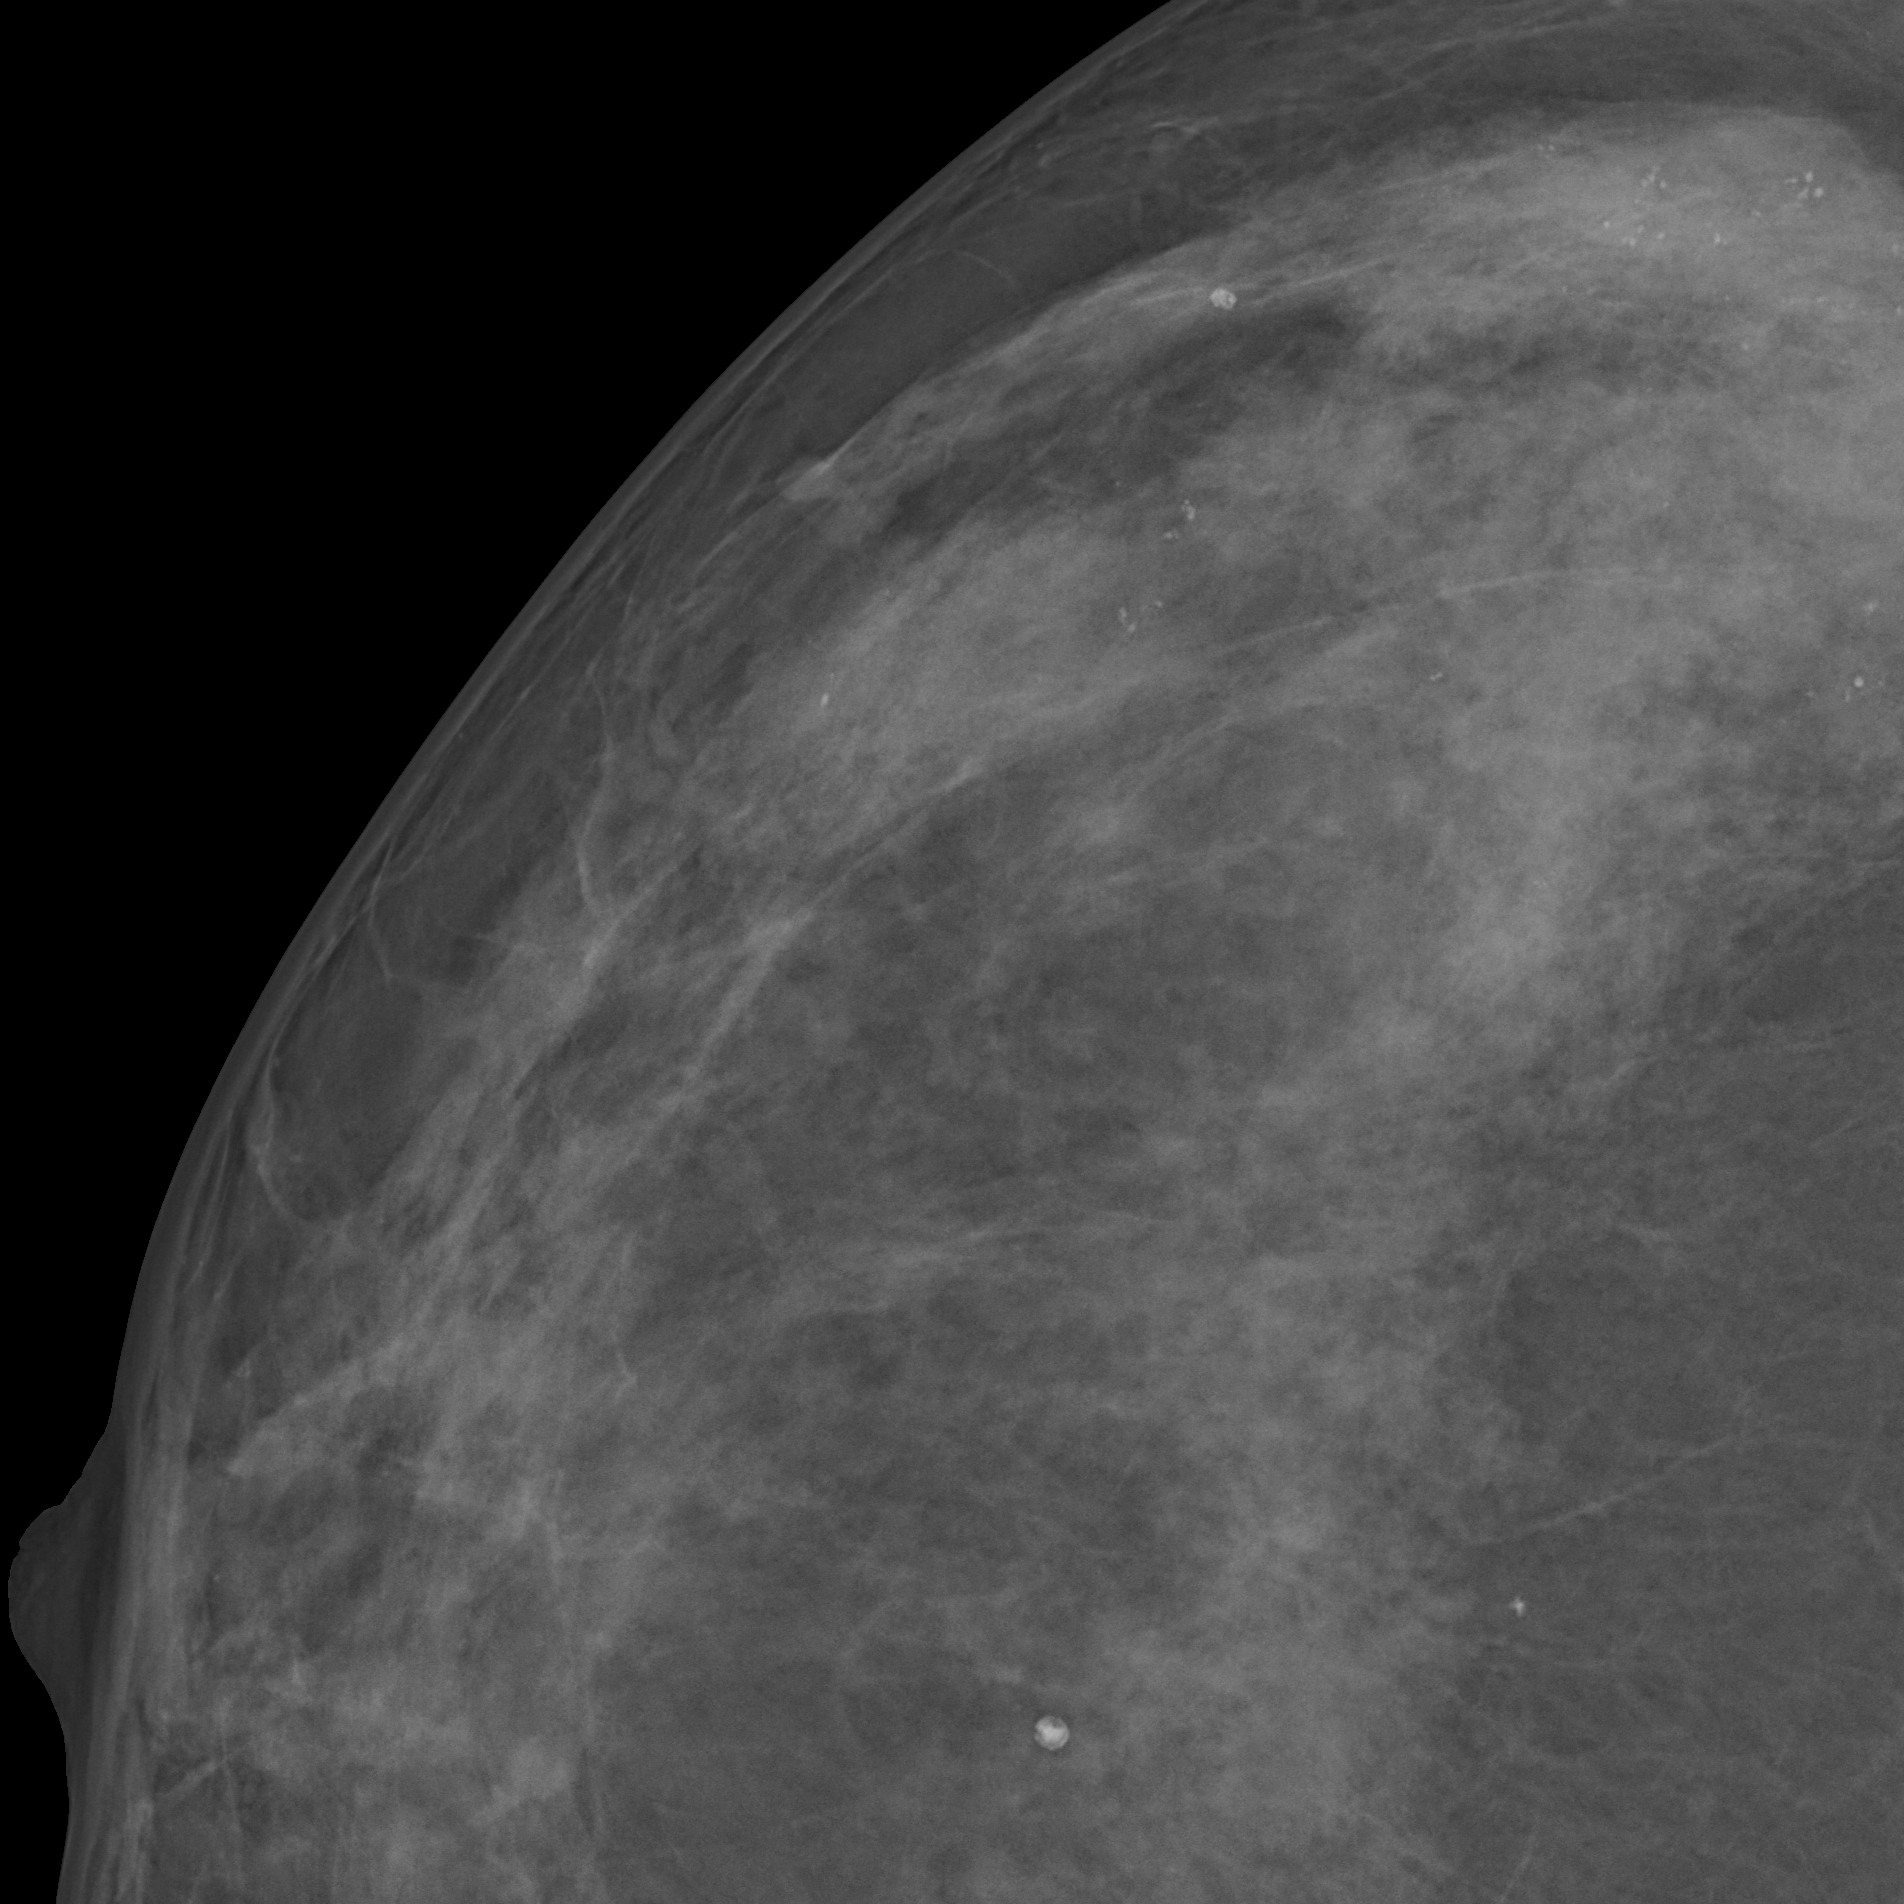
This image is cropped from a mammogram.
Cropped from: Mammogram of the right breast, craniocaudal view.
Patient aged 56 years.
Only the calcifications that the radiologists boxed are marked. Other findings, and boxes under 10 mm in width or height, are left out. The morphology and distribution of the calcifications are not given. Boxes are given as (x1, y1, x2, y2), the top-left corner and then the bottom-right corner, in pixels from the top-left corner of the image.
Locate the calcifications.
In the image, one box marks calcifications, at (728, 120, 1904, 838).